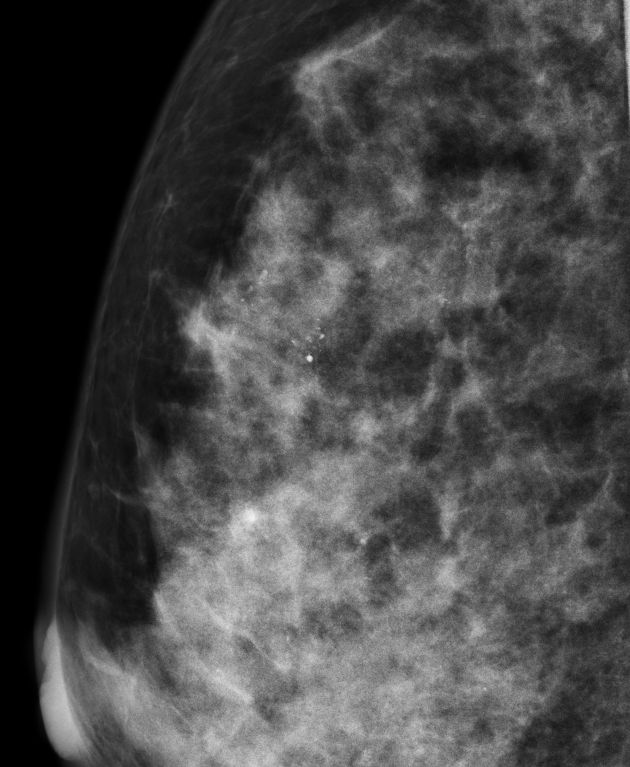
This image is cropped from a mammogram.
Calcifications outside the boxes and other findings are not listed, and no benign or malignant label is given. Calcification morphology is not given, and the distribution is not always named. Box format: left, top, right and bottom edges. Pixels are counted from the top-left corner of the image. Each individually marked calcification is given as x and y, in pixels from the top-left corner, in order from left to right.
Microcalcifications are marked (one box): (left=183, top=224, right=519, bottom=409).
Individual microcalcifications marked (15): (x=242, y=300), (x=251, y=288), (x=252, y=305), (x=265, y=272), (x=293, y=341), (x=308, y=337), (x=309, y=358), (x=314, y=347), (x=317, y=319), (x=318, y=328), (x=320, y=350), (x=322, y=336), (x=432, y=320), (x=442, y=300), (x=443, y=287).